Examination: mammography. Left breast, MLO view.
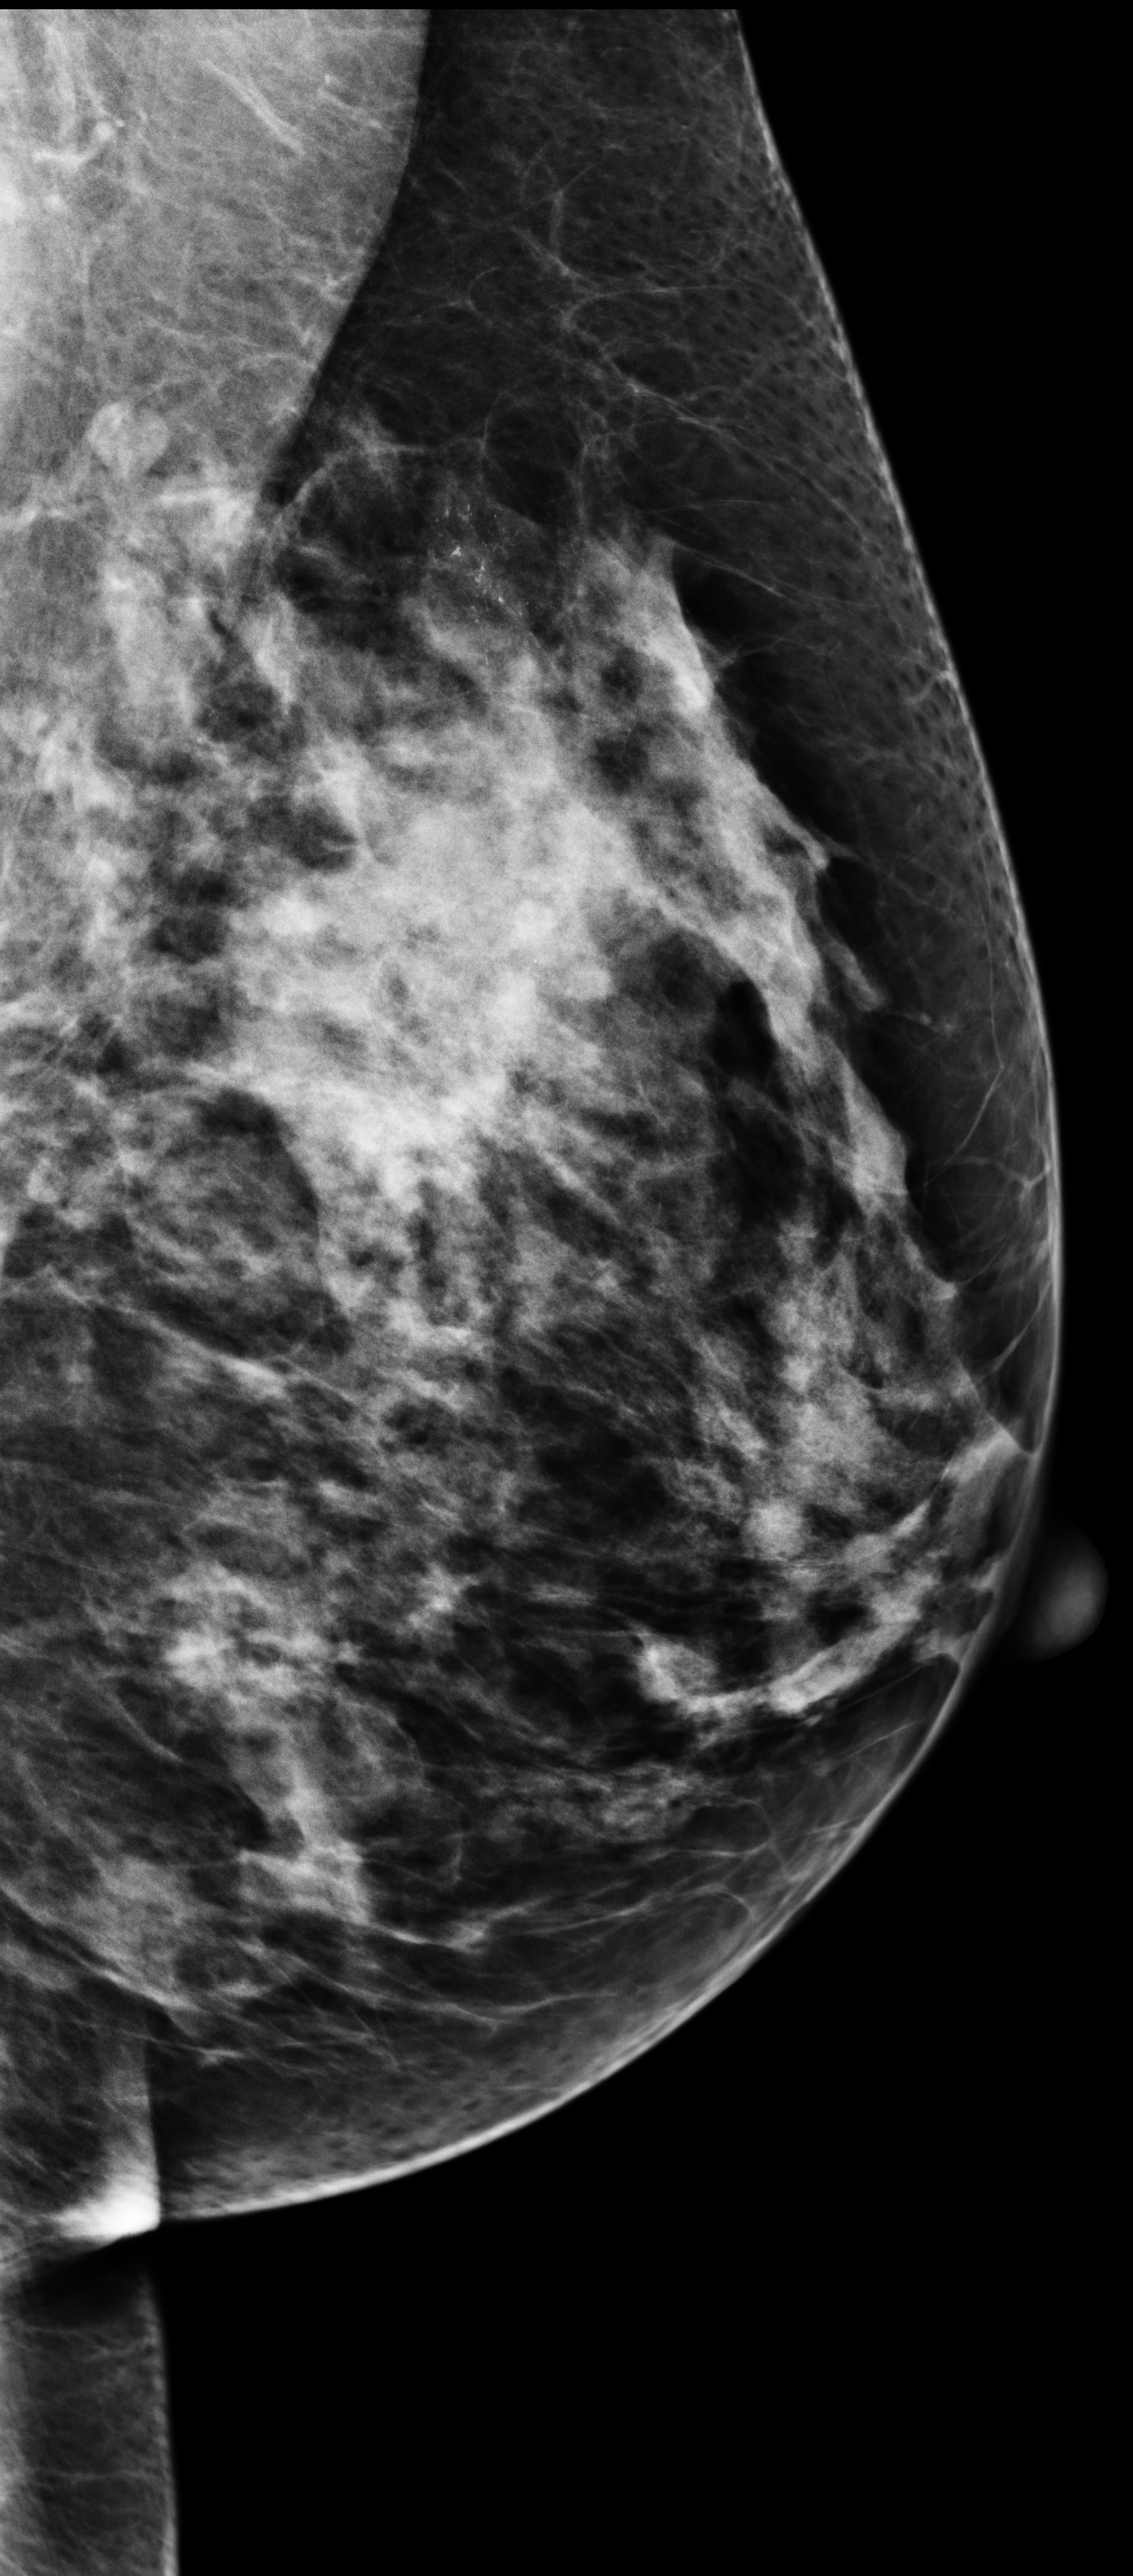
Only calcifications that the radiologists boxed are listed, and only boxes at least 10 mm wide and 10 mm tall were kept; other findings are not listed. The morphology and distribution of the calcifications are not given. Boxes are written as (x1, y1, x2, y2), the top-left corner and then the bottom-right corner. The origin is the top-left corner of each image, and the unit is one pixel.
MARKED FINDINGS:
Marked in image 1: microcalcifications, at (312, 396, 654, 738).
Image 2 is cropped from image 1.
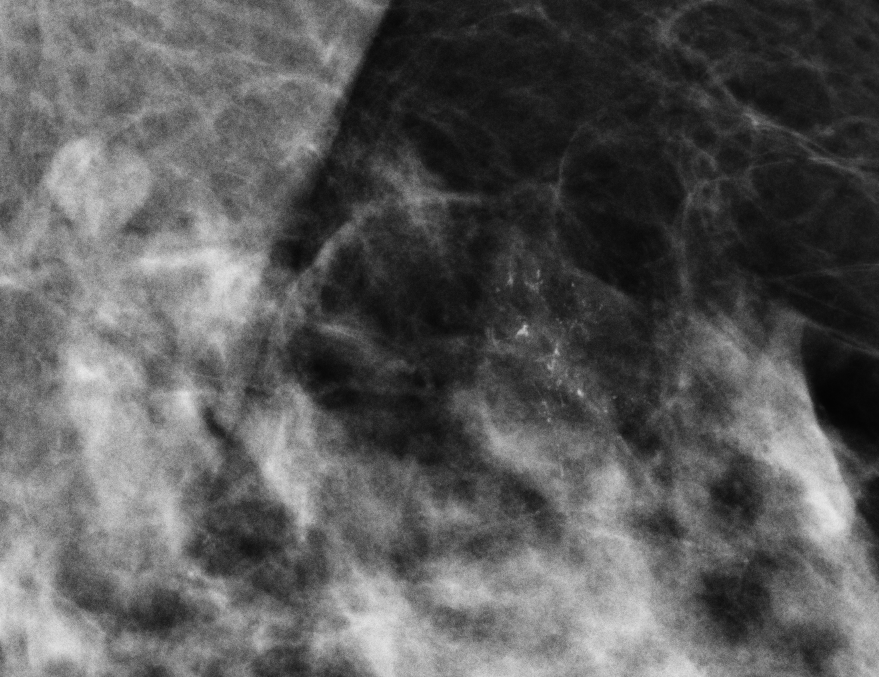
Within this crop (image 2) the box around the marked calcifications lies at (336, 130, 778, 572).